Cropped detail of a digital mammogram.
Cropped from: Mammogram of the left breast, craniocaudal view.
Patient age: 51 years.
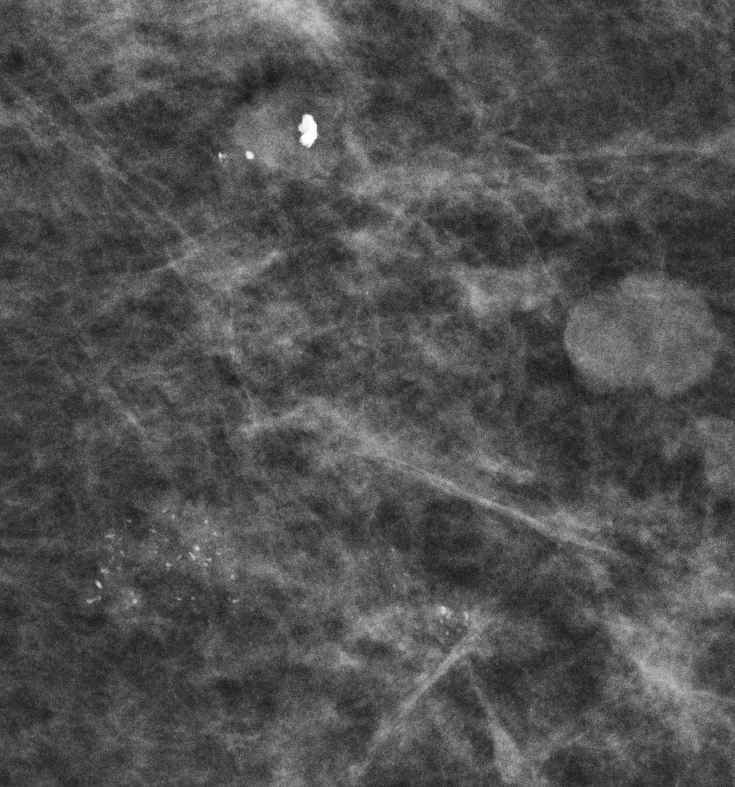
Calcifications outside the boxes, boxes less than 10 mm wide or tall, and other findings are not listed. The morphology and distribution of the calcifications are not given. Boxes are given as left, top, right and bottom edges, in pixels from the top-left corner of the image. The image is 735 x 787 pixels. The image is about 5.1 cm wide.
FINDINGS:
In the image, one box marks microcalcifications, at (left=51, top=463, right=279, bottom=663).
The box measures about 16 x 14 mm (width x height).